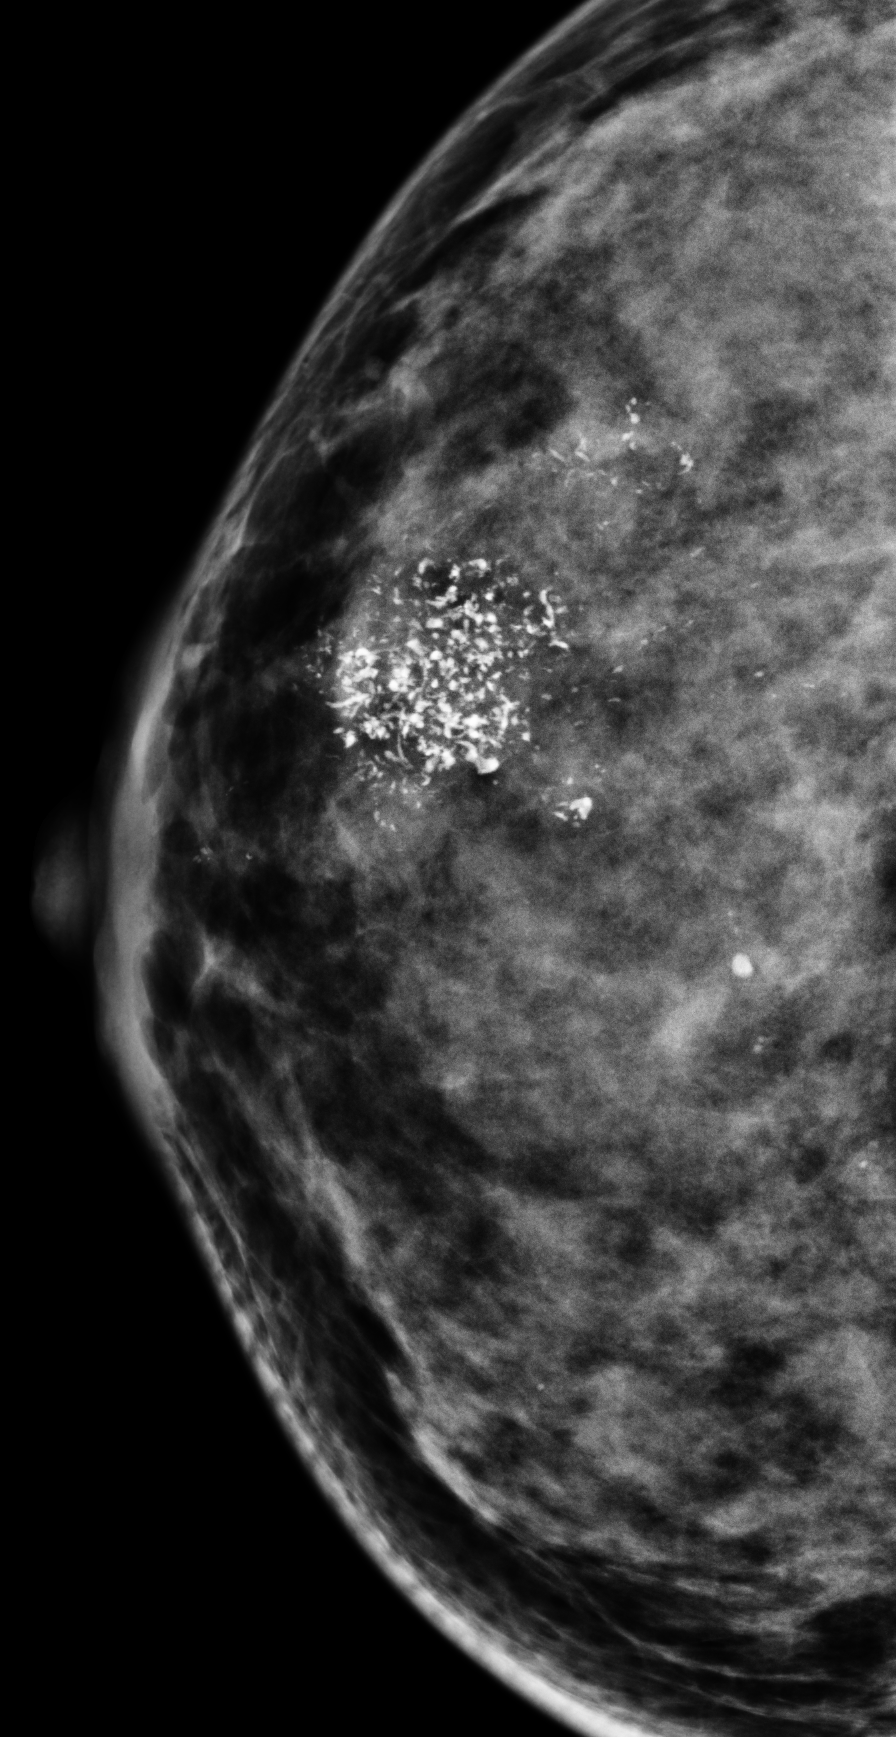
Cropped detail of a digital mammogram.
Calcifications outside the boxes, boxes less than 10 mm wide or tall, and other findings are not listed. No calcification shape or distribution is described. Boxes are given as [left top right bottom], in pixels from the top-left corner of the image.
Marked microcalcifications: [298 382 804 842]